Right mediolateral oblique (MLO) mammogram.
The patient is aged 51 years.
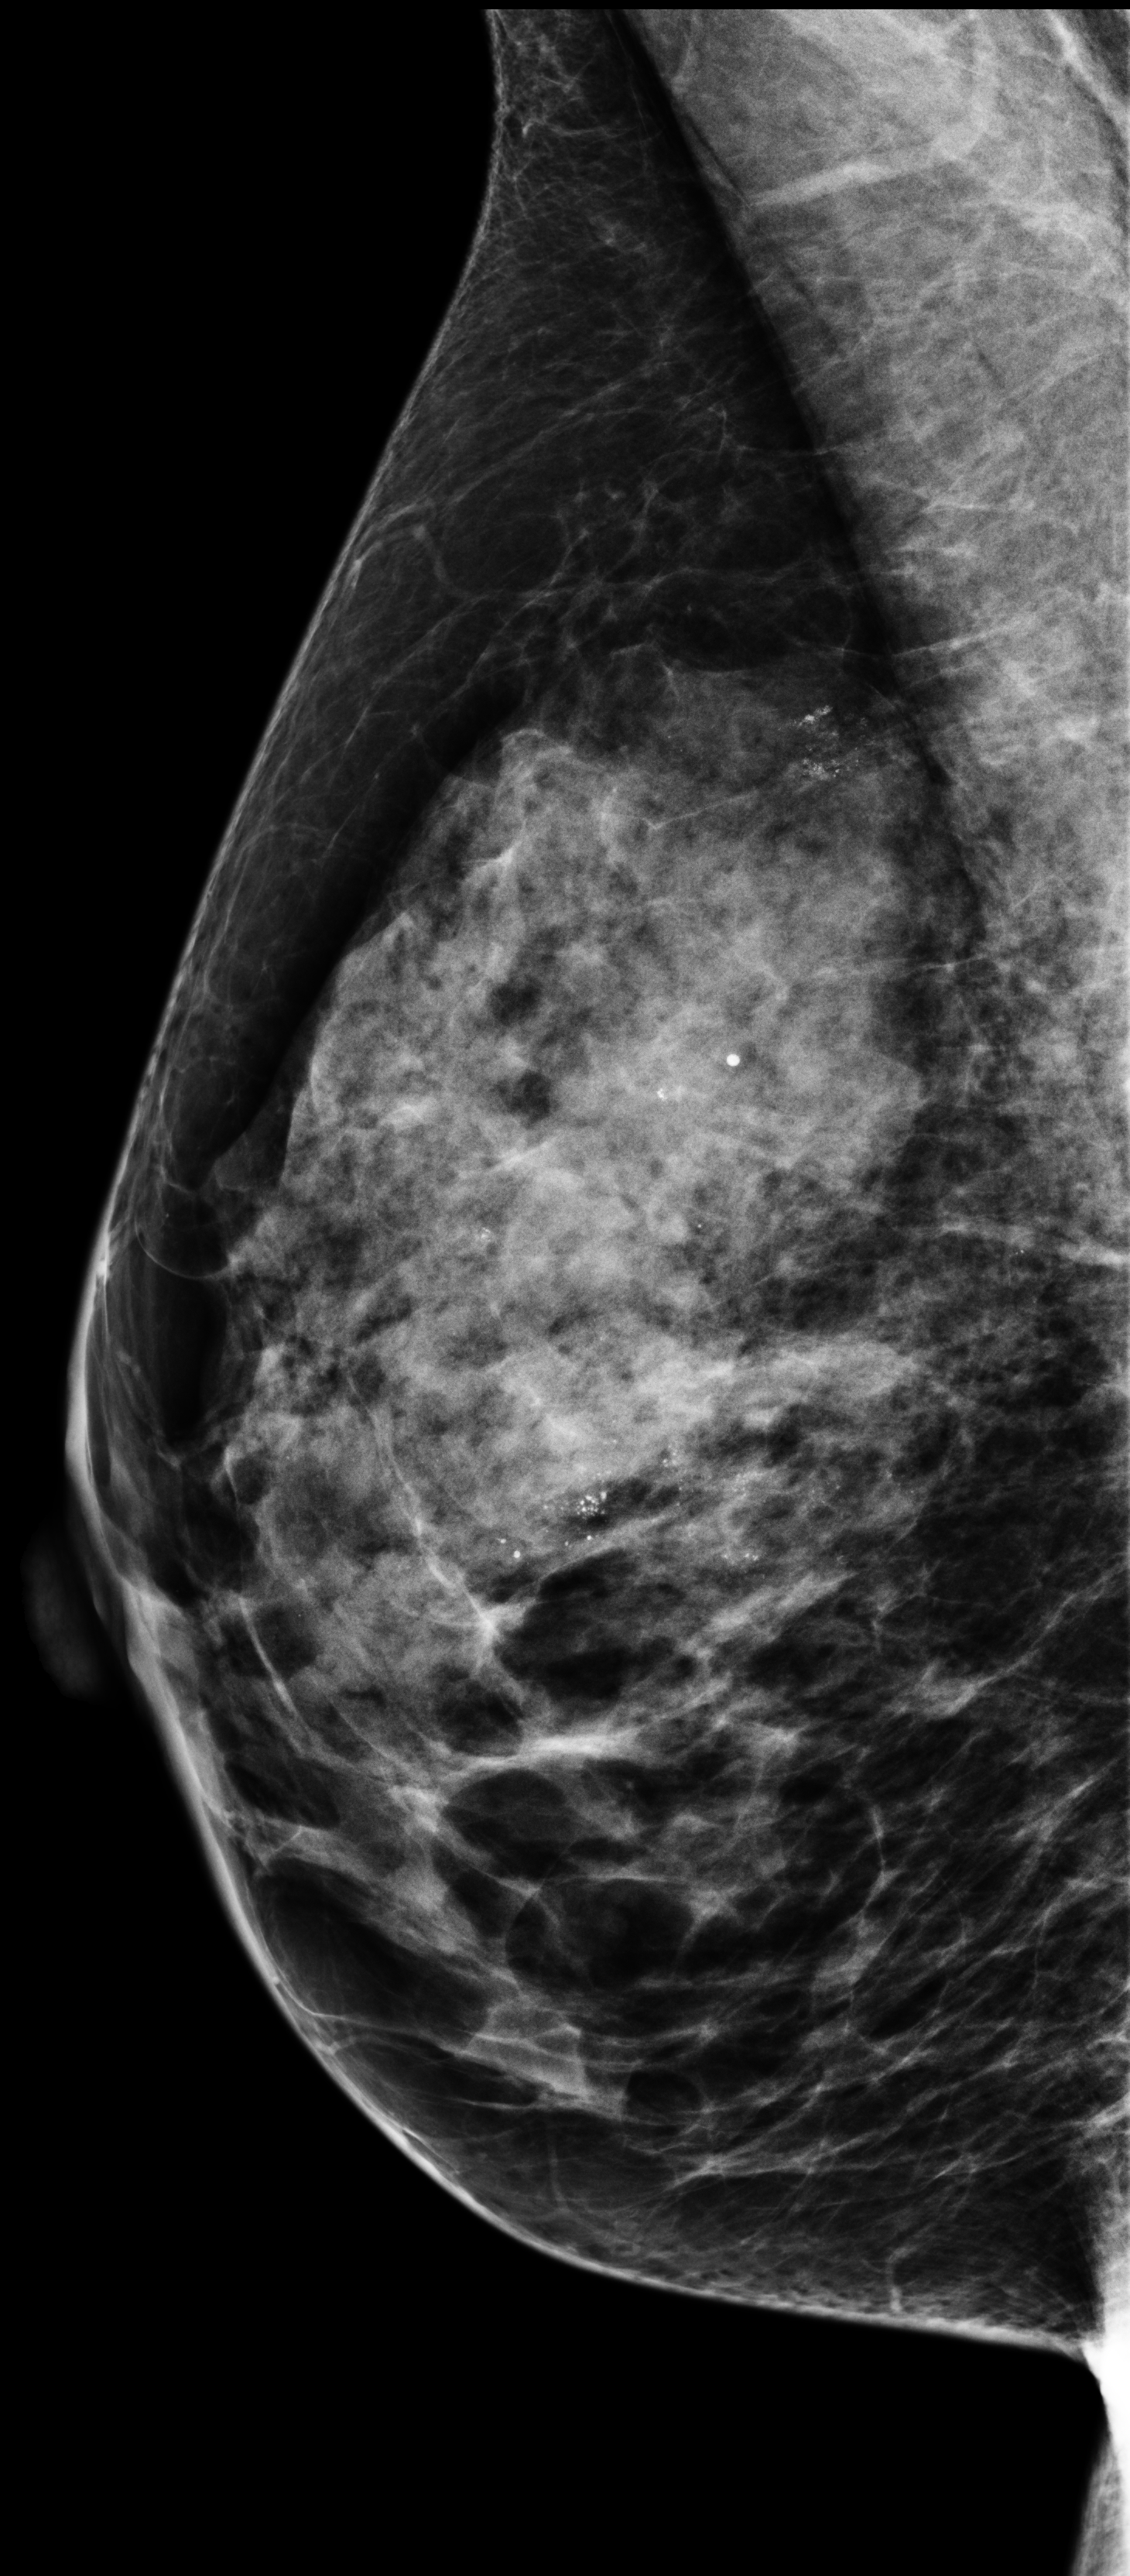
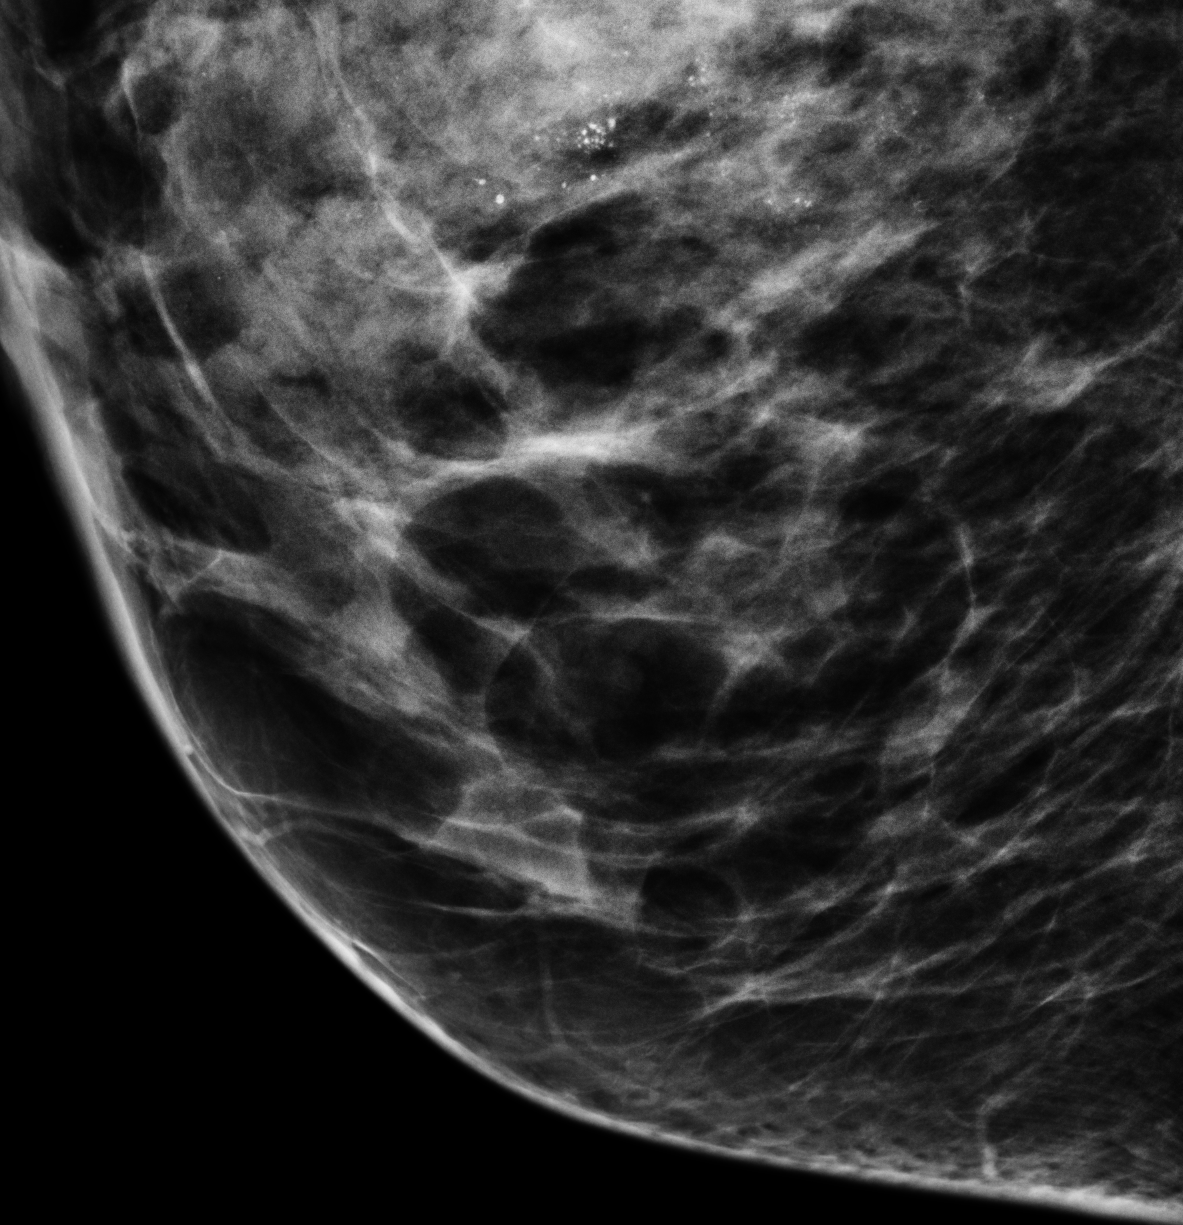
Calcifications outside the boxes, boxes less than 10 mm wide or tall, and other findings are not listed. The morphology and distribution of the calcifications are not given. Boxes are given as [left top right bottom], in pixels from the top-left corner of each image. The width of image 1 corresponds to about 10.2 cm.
In image 1, one box marks calcifications, at [505 1433 937 1608].
Size of the box: about 39 x 16 mm (width x height).
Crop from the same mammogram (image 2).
Within this crop (image 2) the box around the marked calcifications lies at [485 42 1042 269].